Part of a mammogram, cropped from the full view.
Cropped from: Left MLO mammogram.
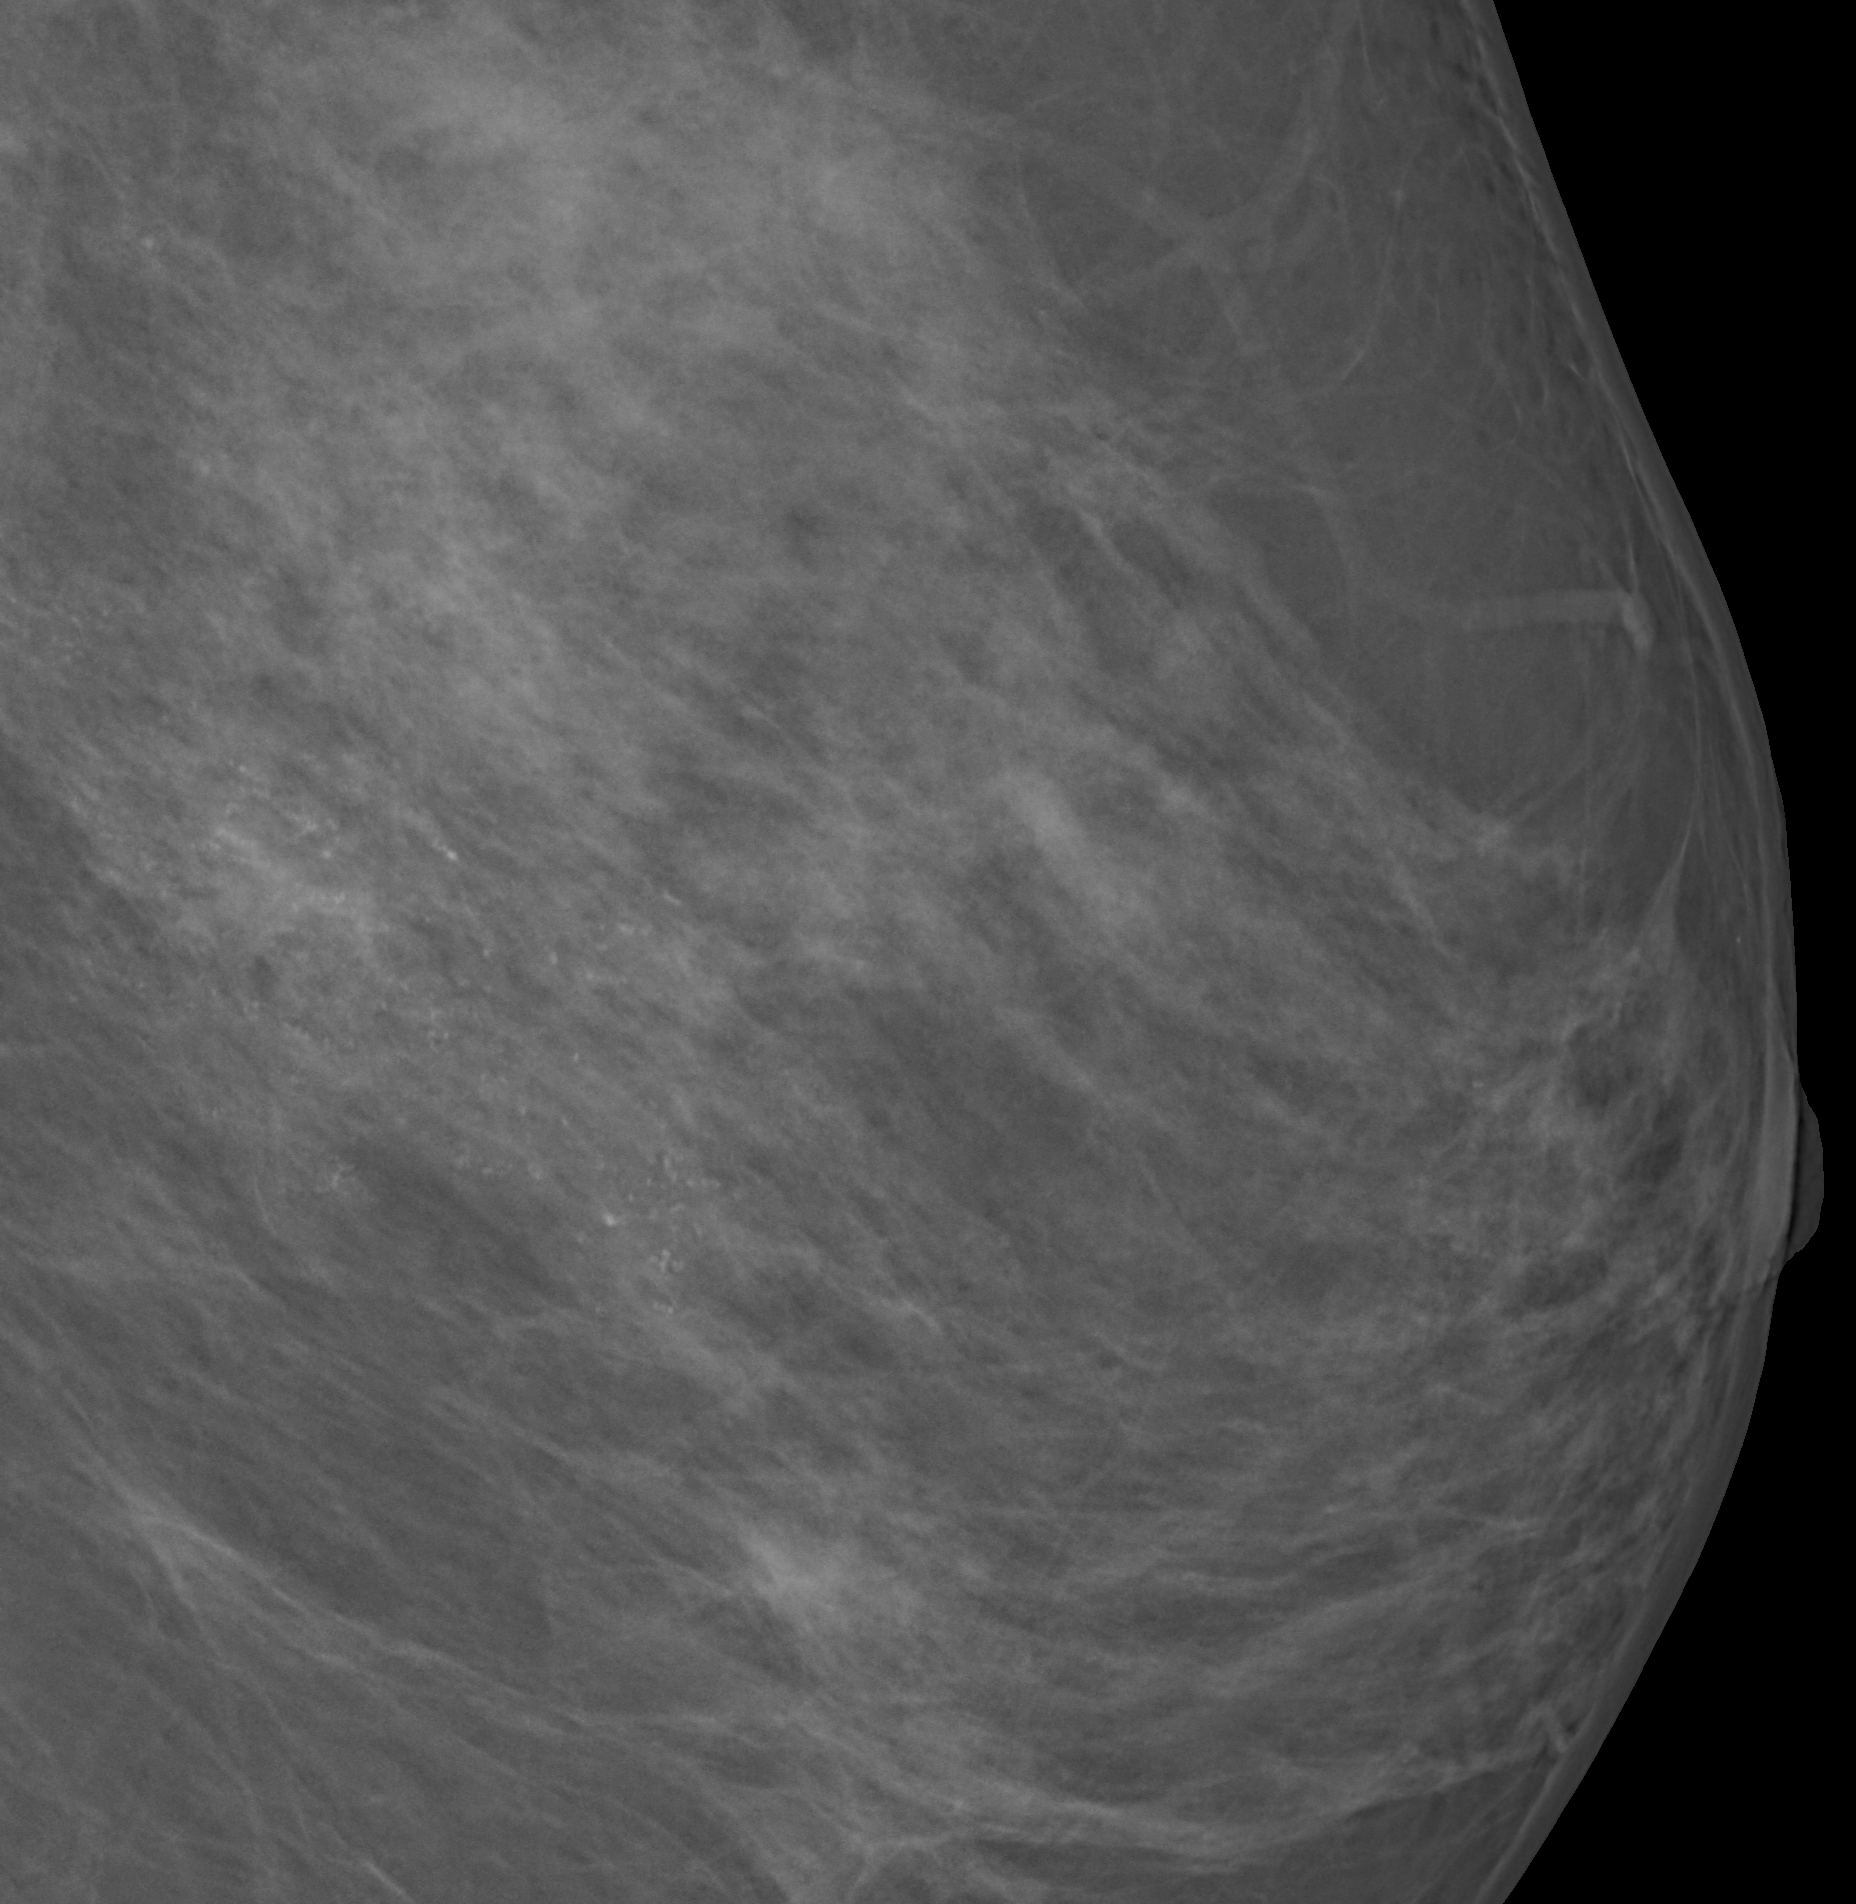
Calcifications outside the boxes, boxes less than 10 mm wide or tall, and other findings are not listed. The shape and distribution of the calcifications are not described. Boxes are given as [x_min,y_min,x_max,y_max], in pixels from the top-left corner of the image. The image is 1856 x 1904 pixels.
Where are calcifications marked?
In the image, one box marks calcifications, at [19,537,751,1351].